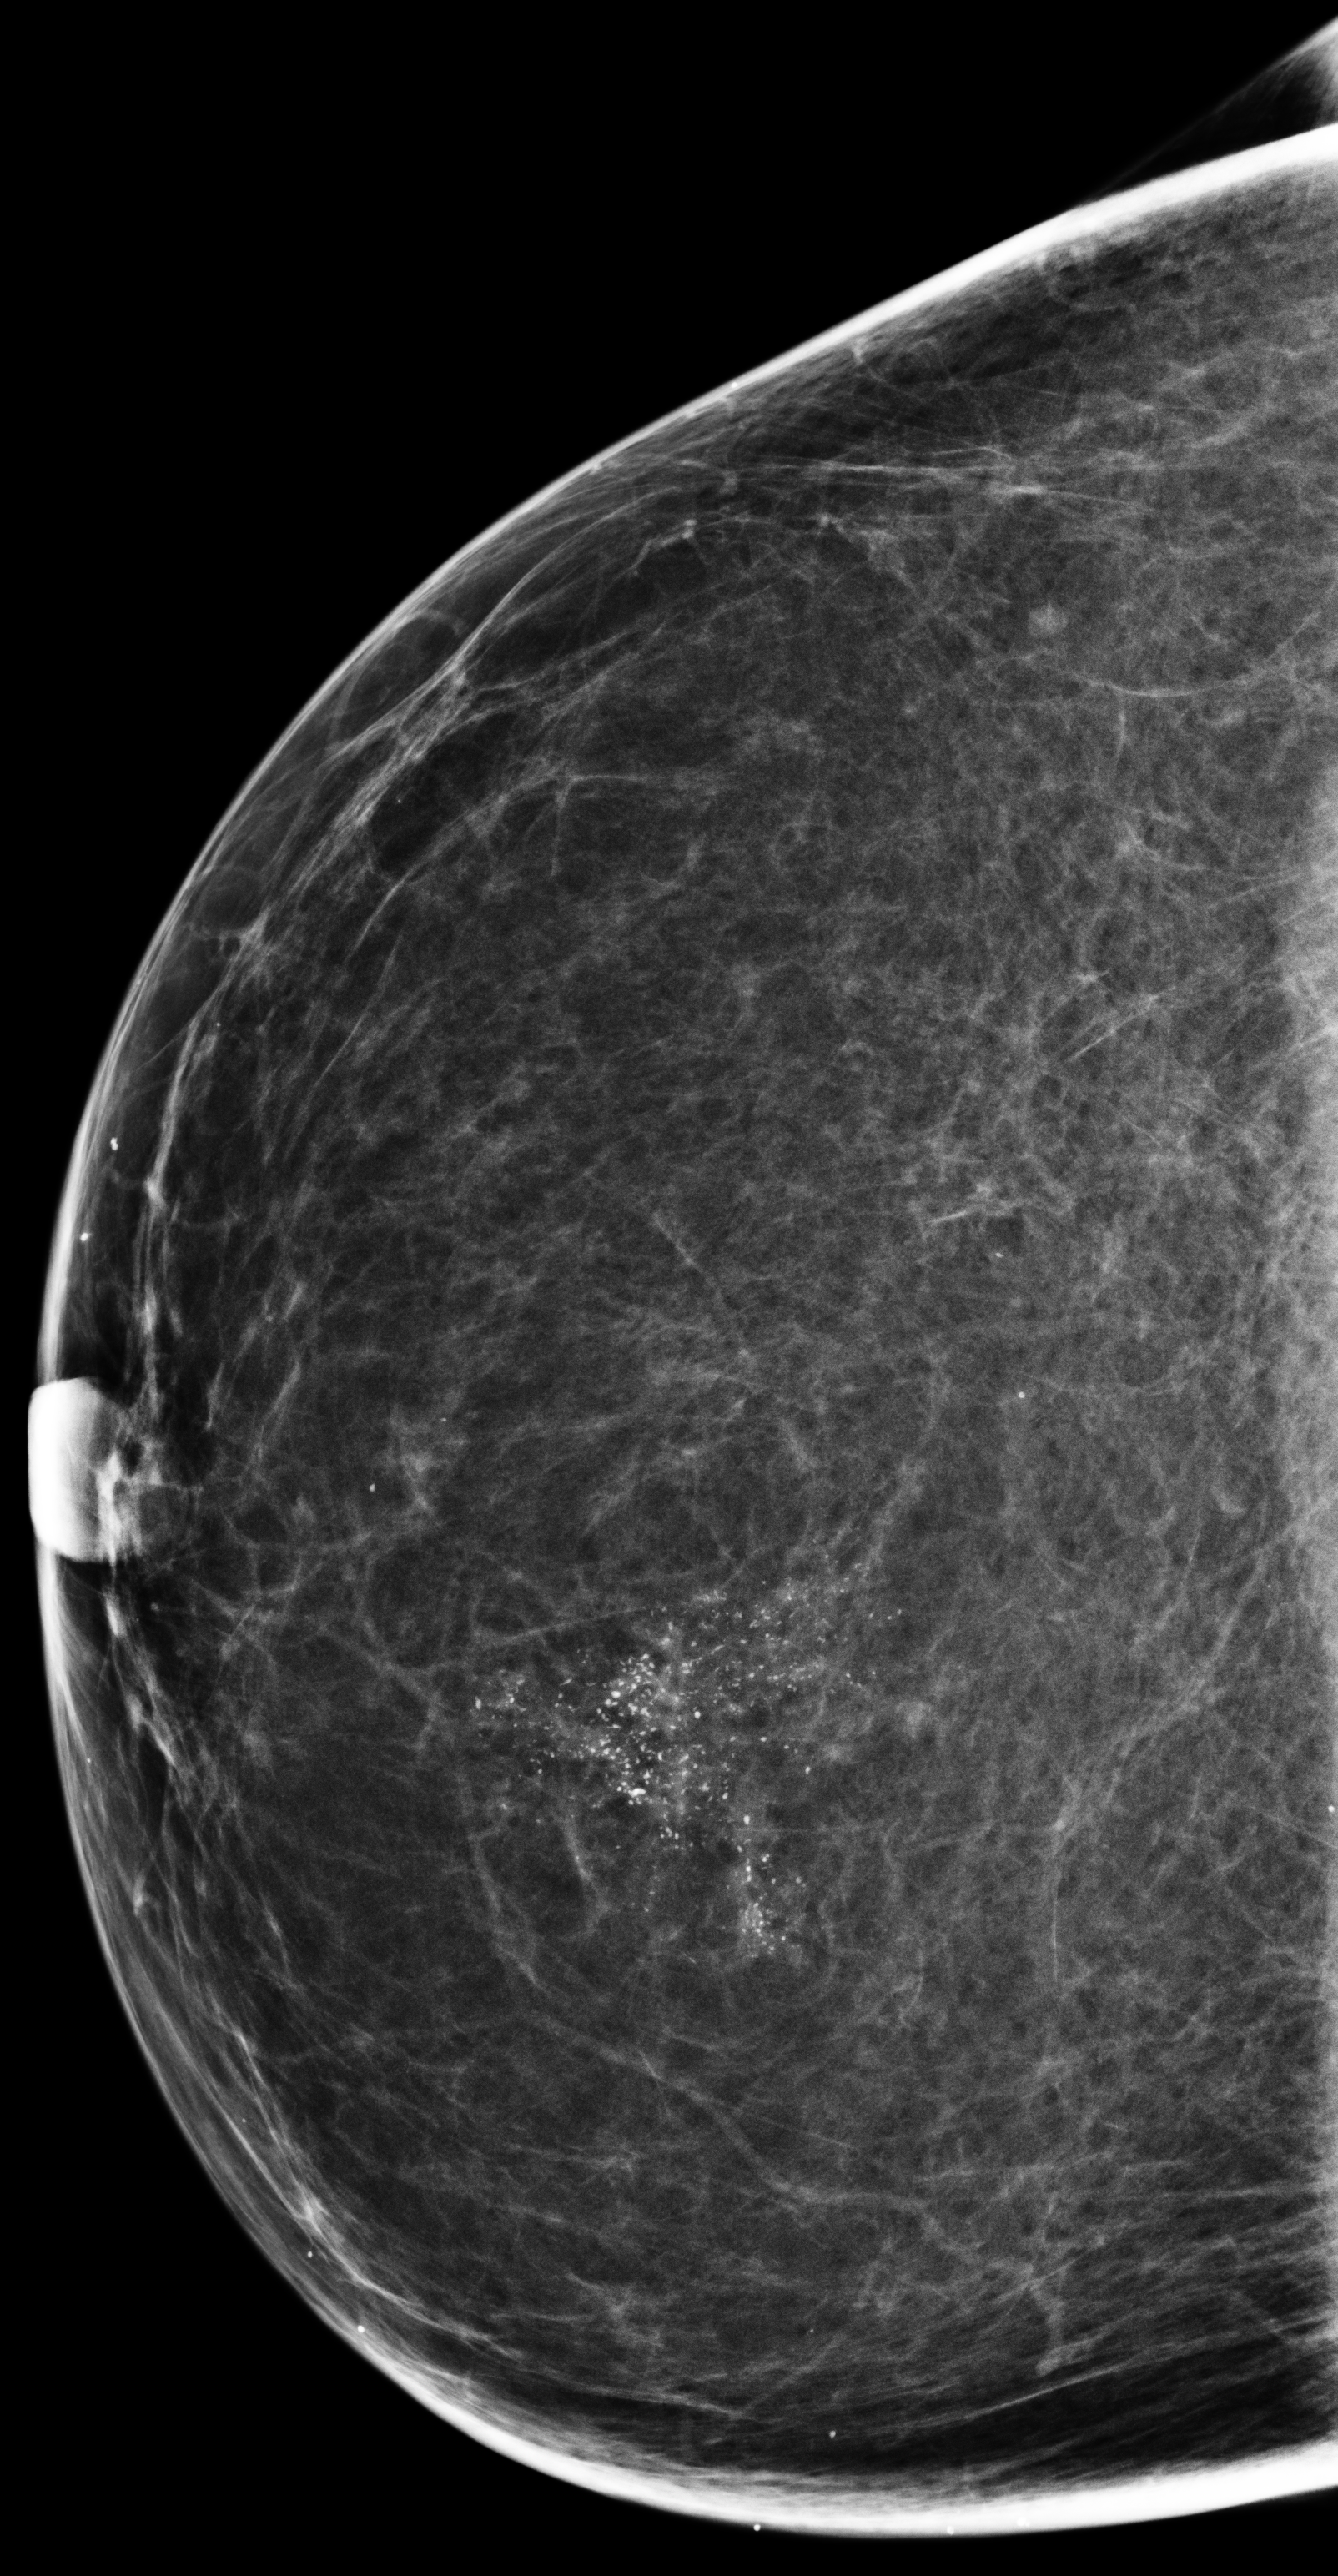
Craniocaudal view, right breast, digital mammogram.
Mammography unit: Hologic.
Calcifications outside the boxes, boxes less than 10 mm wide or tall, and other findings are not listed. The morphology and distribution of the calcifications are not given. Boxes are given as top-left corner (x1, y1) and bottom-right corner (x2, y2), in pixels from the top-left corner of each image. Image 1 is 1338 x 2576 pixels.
The radiologists marked calcifications in image 1: {"x1": 450, "y1": 1537, "x2": 963, "y2": 1969}.
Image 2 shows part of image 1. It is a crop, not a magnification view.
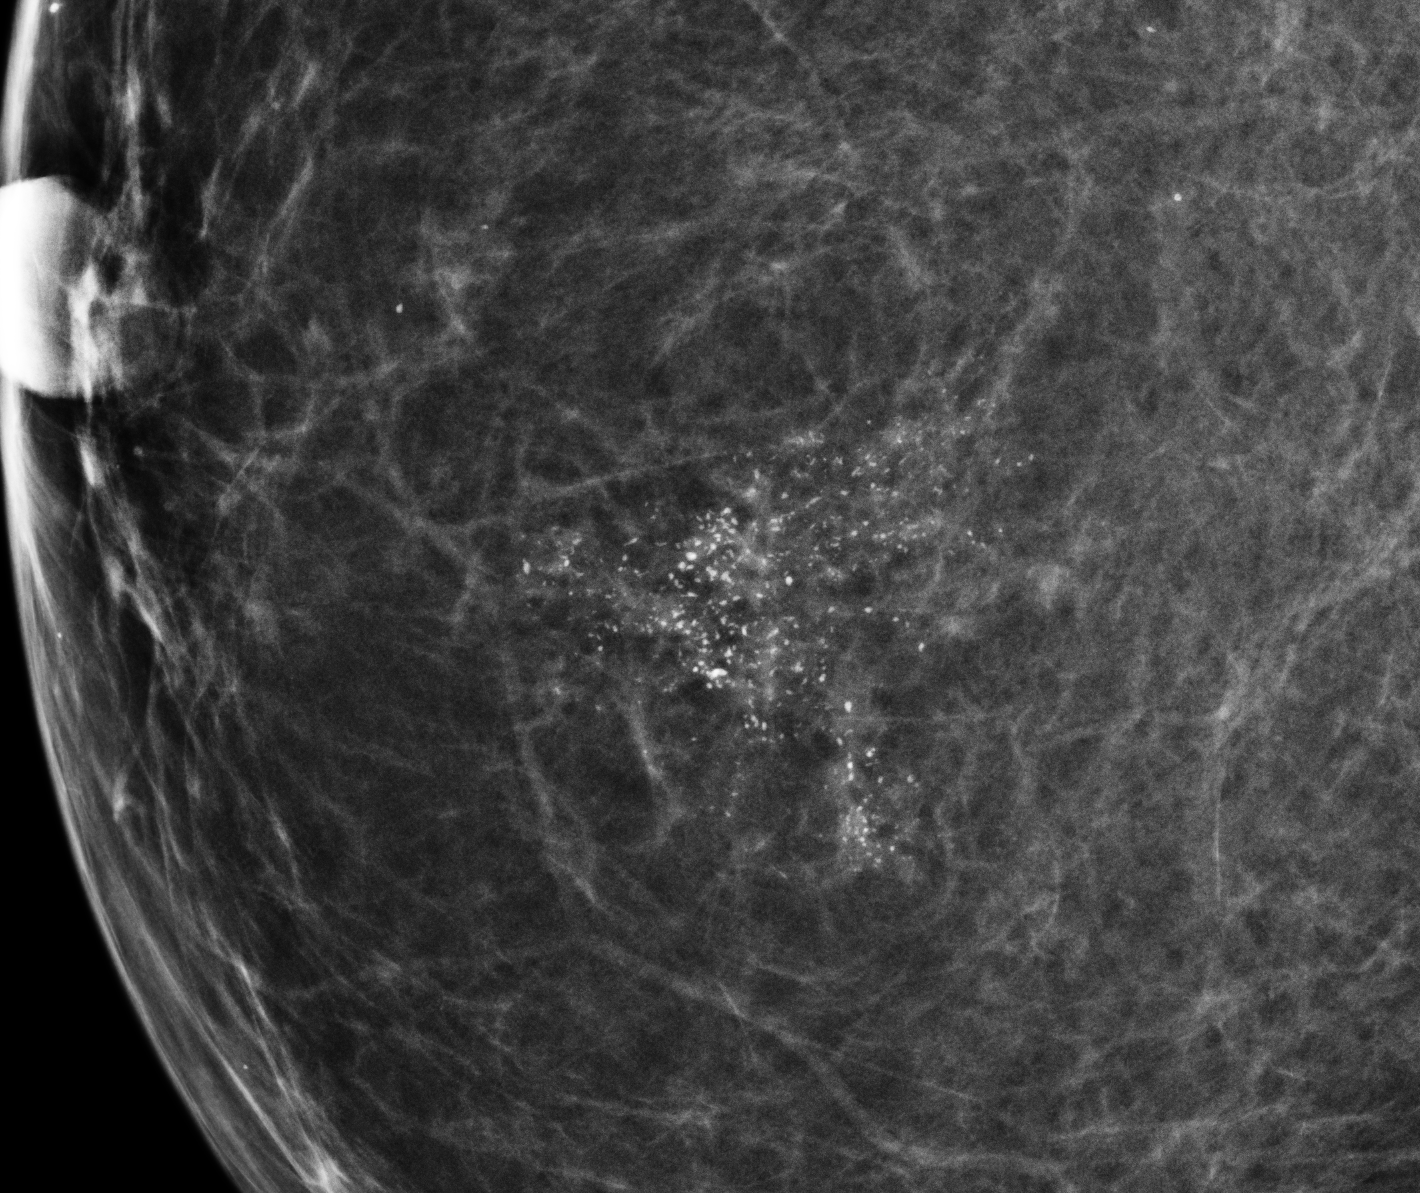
Within this crop (image 2) the box around the marked calcifications lies at {"x1": 493, "y1": 368, "x2": 1107, "y2": 885}.